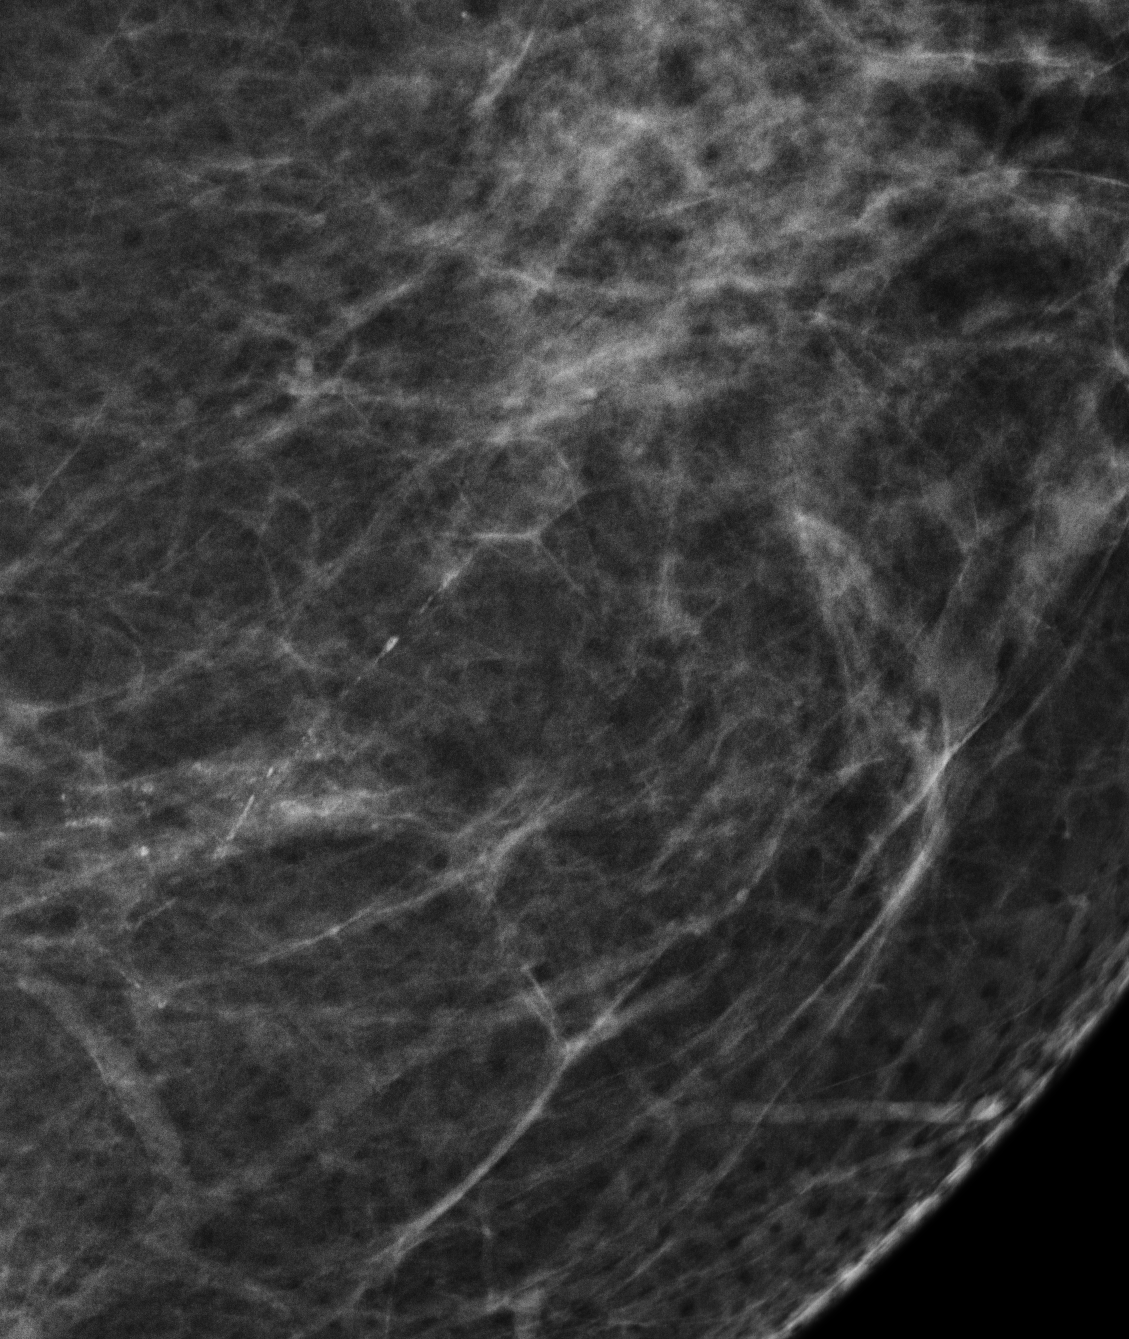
Cropped detail of a digital mammogram.
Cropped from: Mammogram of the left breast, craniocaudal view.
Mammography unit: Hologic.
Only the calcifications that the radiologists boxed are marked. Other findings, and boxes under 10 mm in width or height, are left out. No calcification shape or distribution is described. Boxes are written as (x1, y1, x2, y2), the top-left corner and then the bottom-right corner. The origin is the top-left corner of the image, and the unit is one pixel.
Marked microcalcifications: (83, 679, 394, 904)